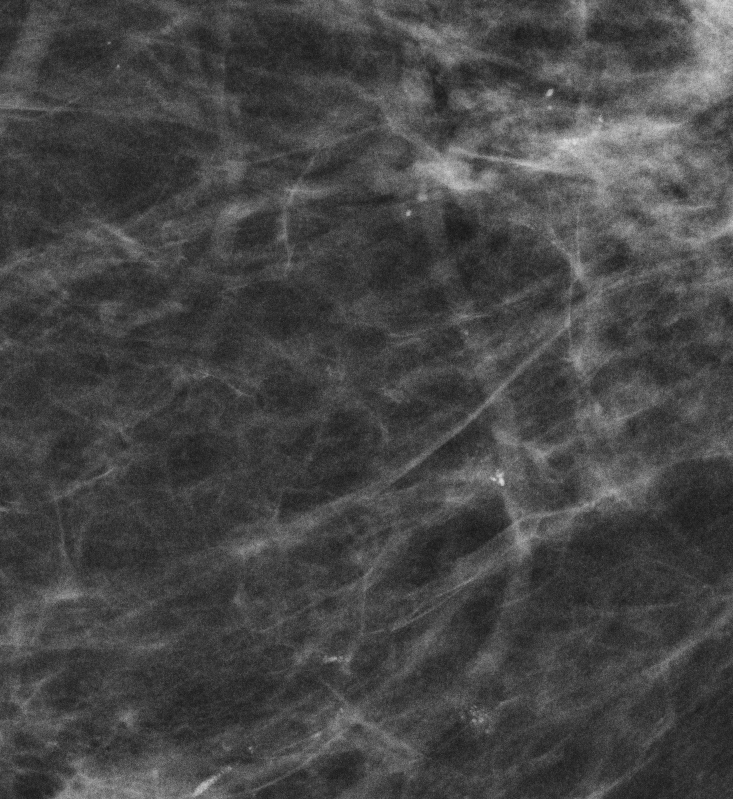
Cropped detail of a digital mammogram.
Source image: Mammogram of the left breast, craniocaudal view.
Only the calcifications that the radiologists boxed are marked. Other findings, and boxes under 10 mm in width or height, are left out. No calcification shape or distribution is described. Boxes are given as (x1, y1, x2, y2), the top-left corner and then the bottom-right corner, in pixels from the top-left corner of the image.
Marked microcalcifications: (381, 38, 633, 259)